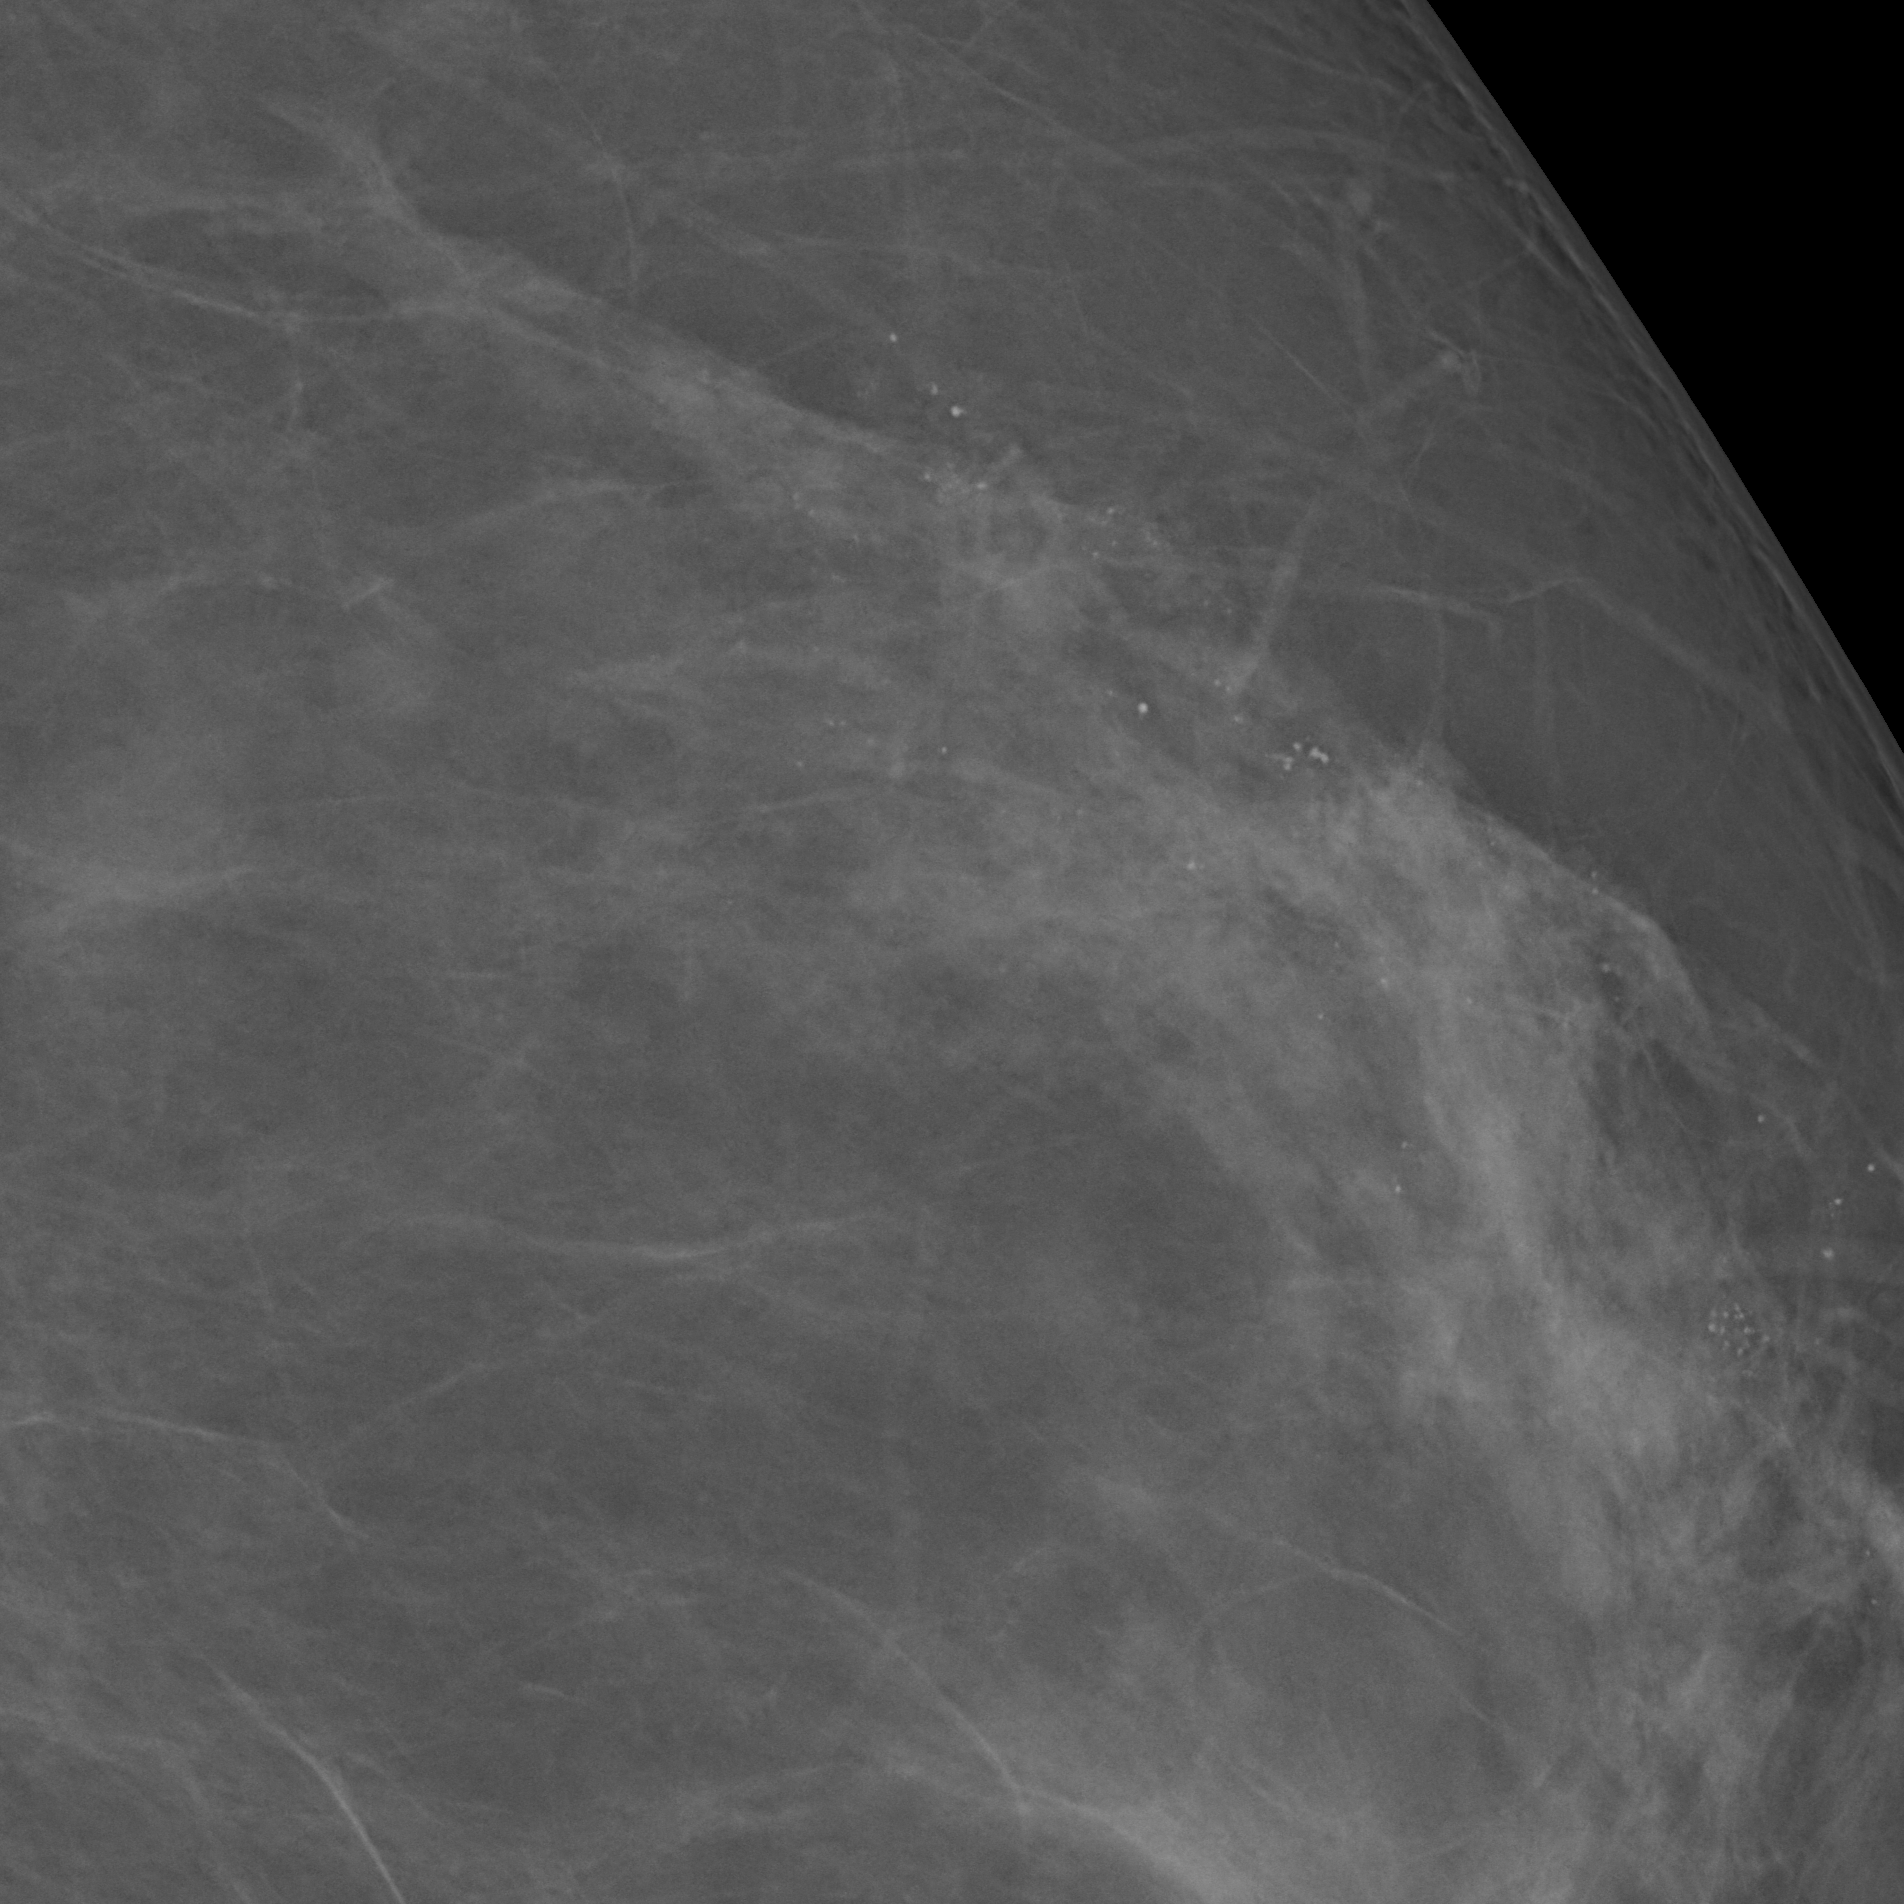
Part of a mammogram, cropped from the full view.
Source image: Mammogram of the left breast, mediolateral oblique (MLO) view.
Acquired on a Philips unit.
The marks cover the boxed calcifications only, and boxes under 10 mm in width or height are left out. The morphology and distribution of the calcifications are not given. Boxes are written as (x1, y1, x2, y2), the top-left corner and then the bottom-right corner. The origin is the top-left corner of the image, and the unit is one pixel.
Microcalcifications are marked (one box): (776, 315, 1860, 1433).